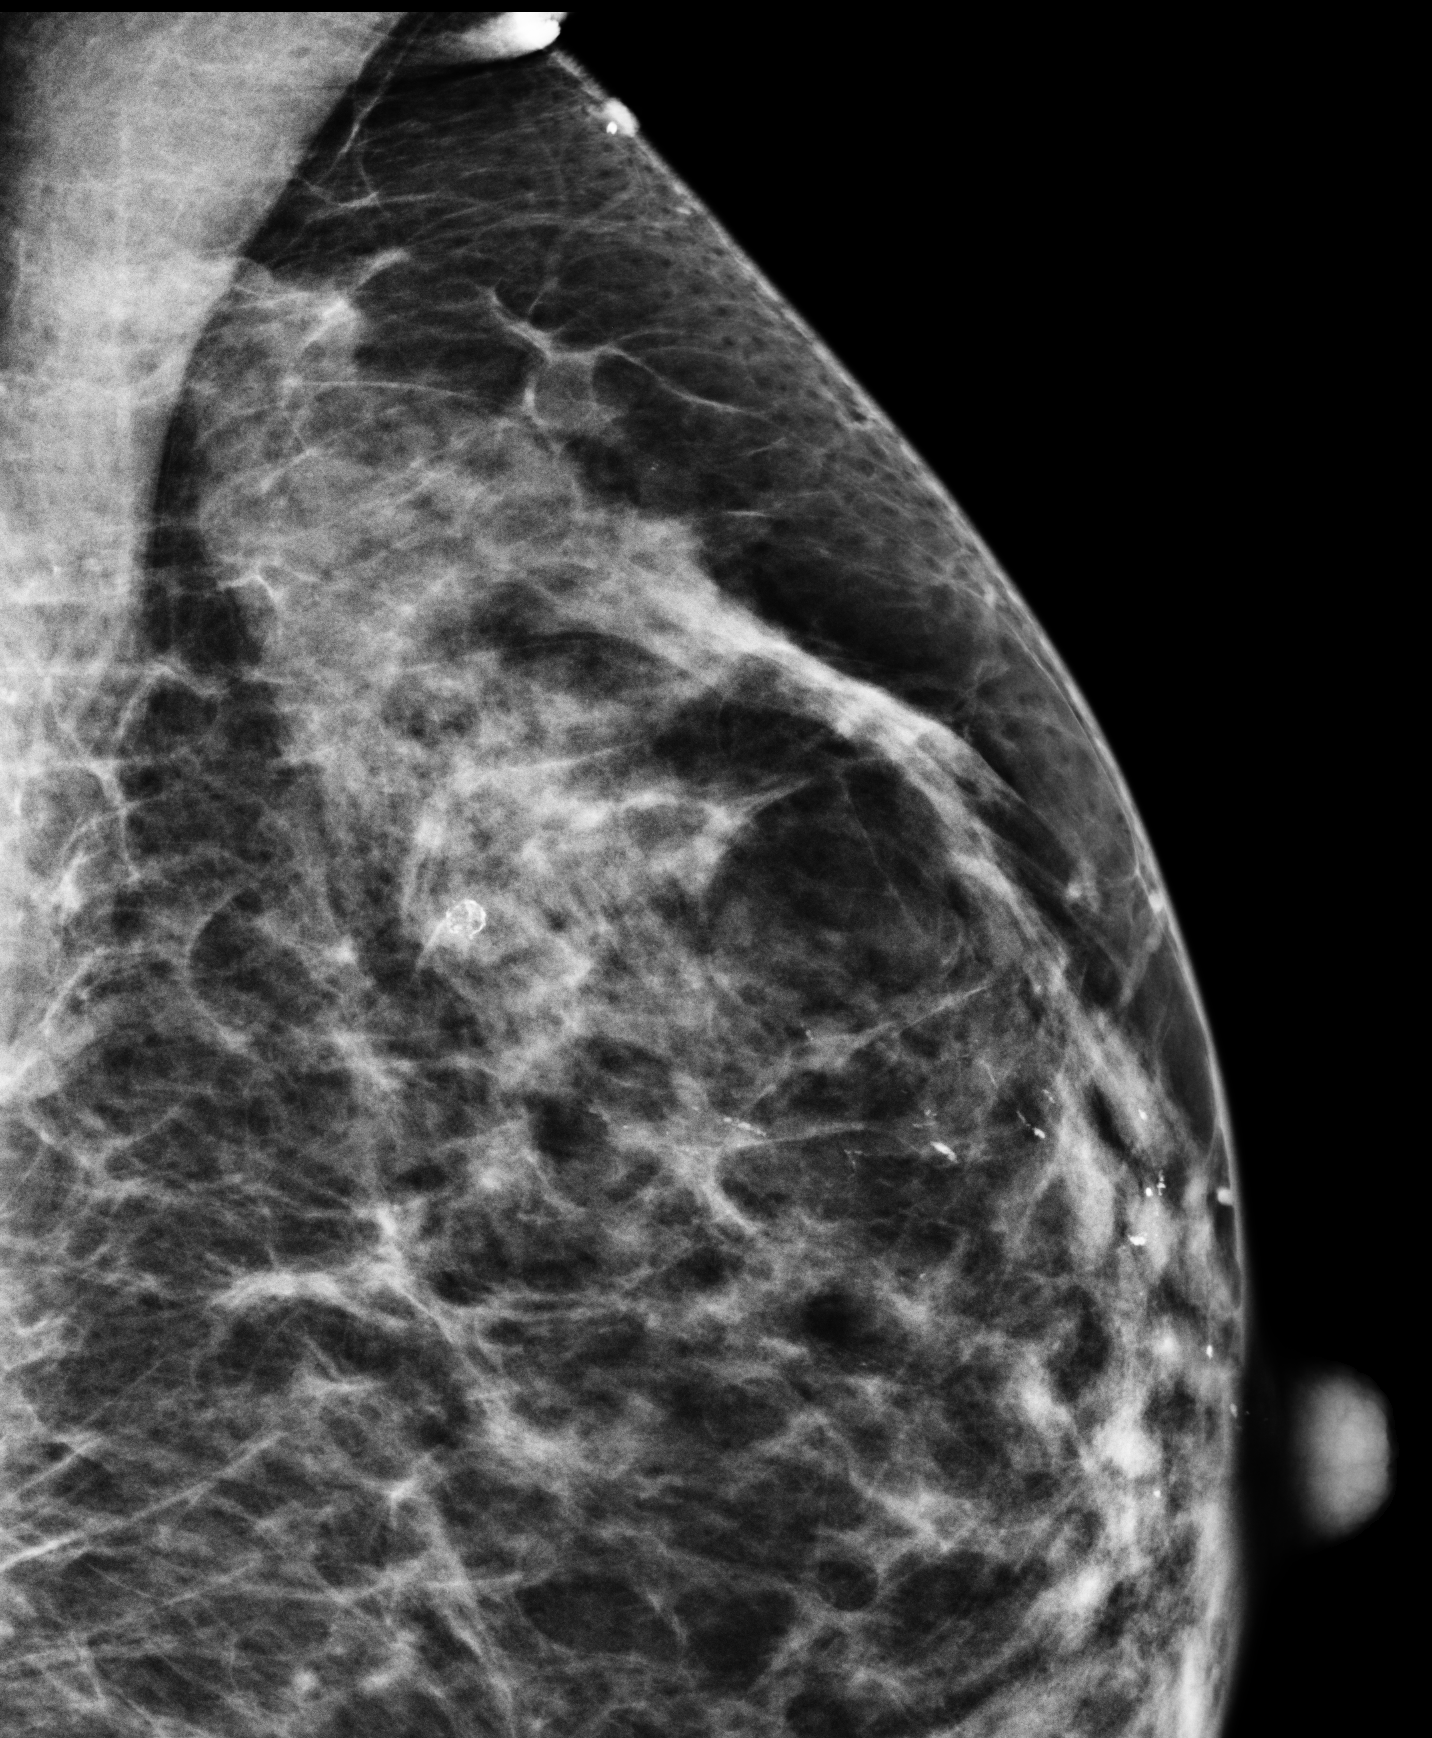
This image is cropped from a mammogram.
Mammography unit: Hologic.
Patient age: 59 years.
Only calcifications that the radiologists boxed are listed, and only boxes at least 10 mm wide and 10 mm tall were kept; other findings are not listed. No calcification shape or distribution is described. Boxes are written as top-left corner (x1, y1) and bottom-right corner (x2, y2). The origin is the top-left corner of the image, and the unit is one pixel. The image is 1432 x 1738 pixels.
Marked: calcifications, at {"x1": 596, "y1": 1051, "x2": 1183, "y2": 1260}.